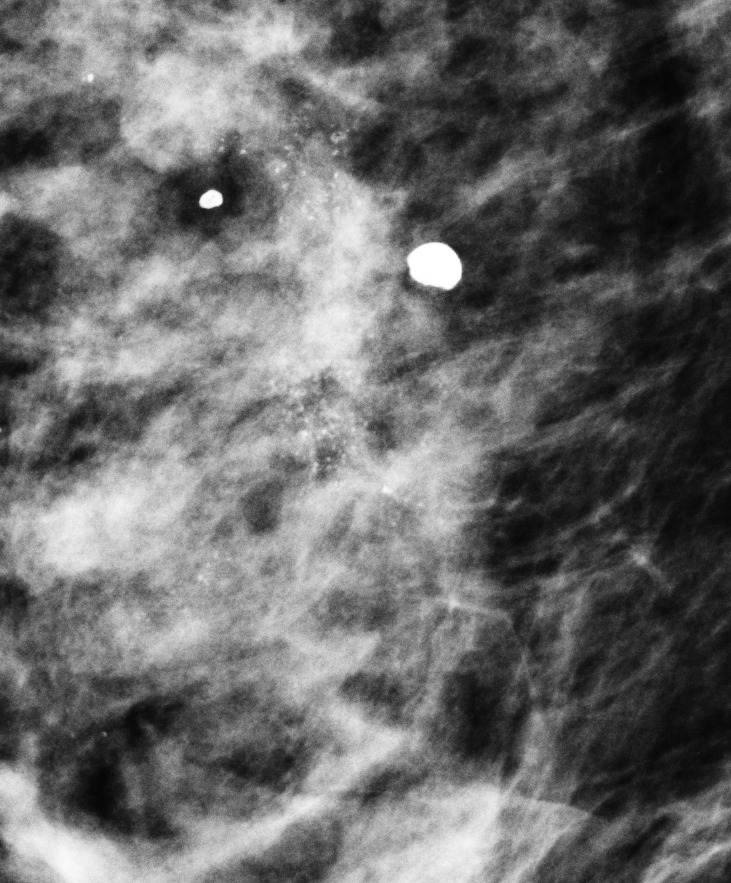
Cropped detail of a digital mammogram.
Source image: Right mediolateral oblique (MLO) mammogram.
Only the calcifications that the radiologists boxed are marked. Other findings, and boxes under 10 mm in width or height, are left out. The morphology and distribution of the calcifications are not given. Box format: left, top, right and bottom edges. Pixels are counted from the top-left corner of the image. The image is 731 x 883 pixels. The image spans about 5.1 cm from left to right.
Marked: calcifications, at {"left": 218, "top": 86, "right": 392, "bottom": 246} and {"left": 228, "top": 332, "right": 430, "bottom": 514}.
Size of the boxes: about 12 x 11 mm and 14 x 13 mm (width x height).